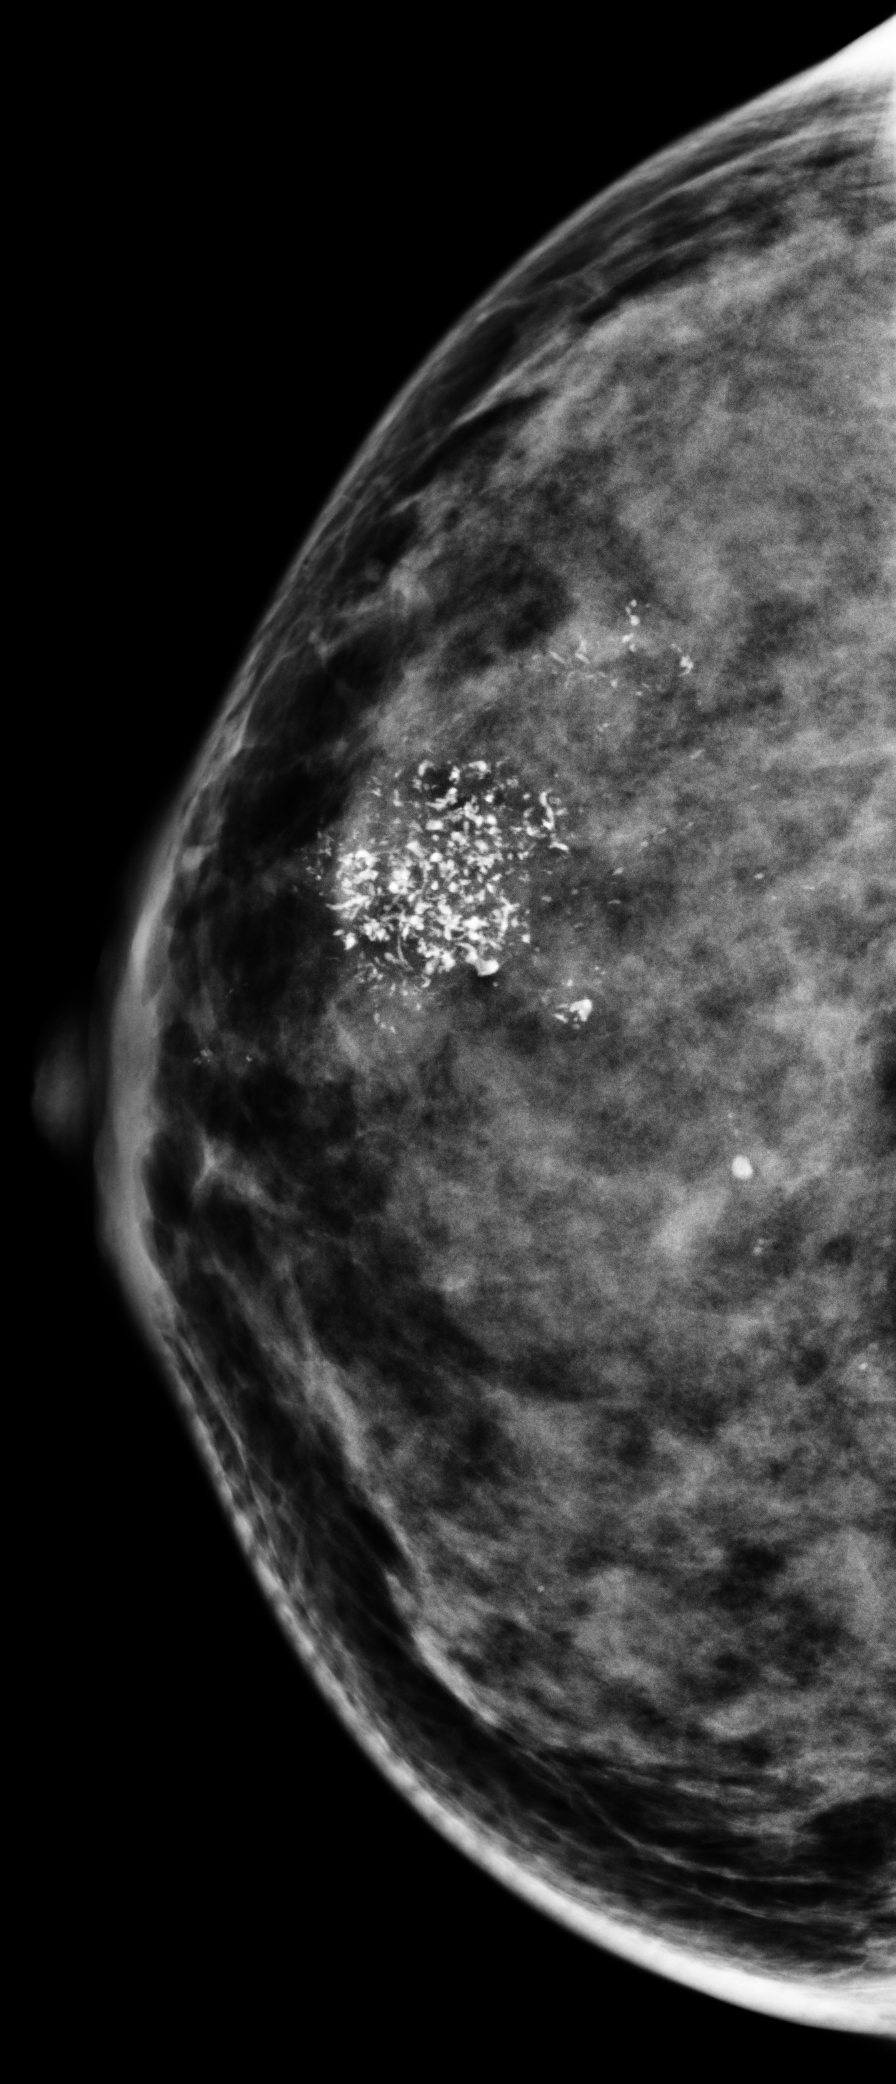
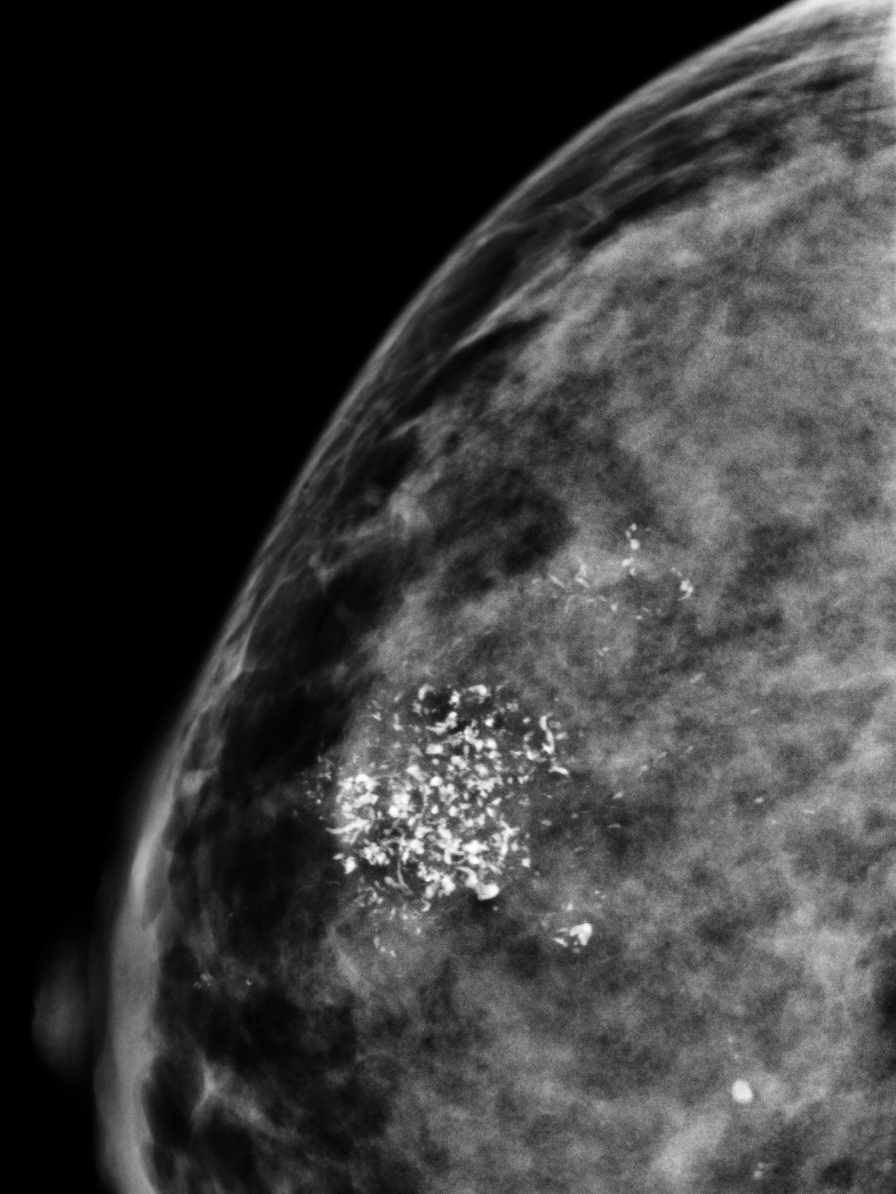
Digital mammography, right breast, craniocaudal projection.
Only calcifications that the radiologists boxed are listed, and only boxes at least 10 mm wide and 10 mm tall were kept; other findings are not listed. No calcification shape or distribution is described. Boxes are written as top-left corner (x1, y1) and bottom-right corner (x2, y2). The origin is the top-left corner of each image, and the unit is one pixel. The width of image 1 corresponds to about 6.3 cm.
Marked microcalcifications in image 1: (x1=298, y1=584, x2=804, y2=1044)
Box size (width x height): about 35 x 32 mm
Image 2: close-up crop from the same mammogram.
Marked microcalcifications in image 2: (x1=298, y1=508, x2=804, y2=968)